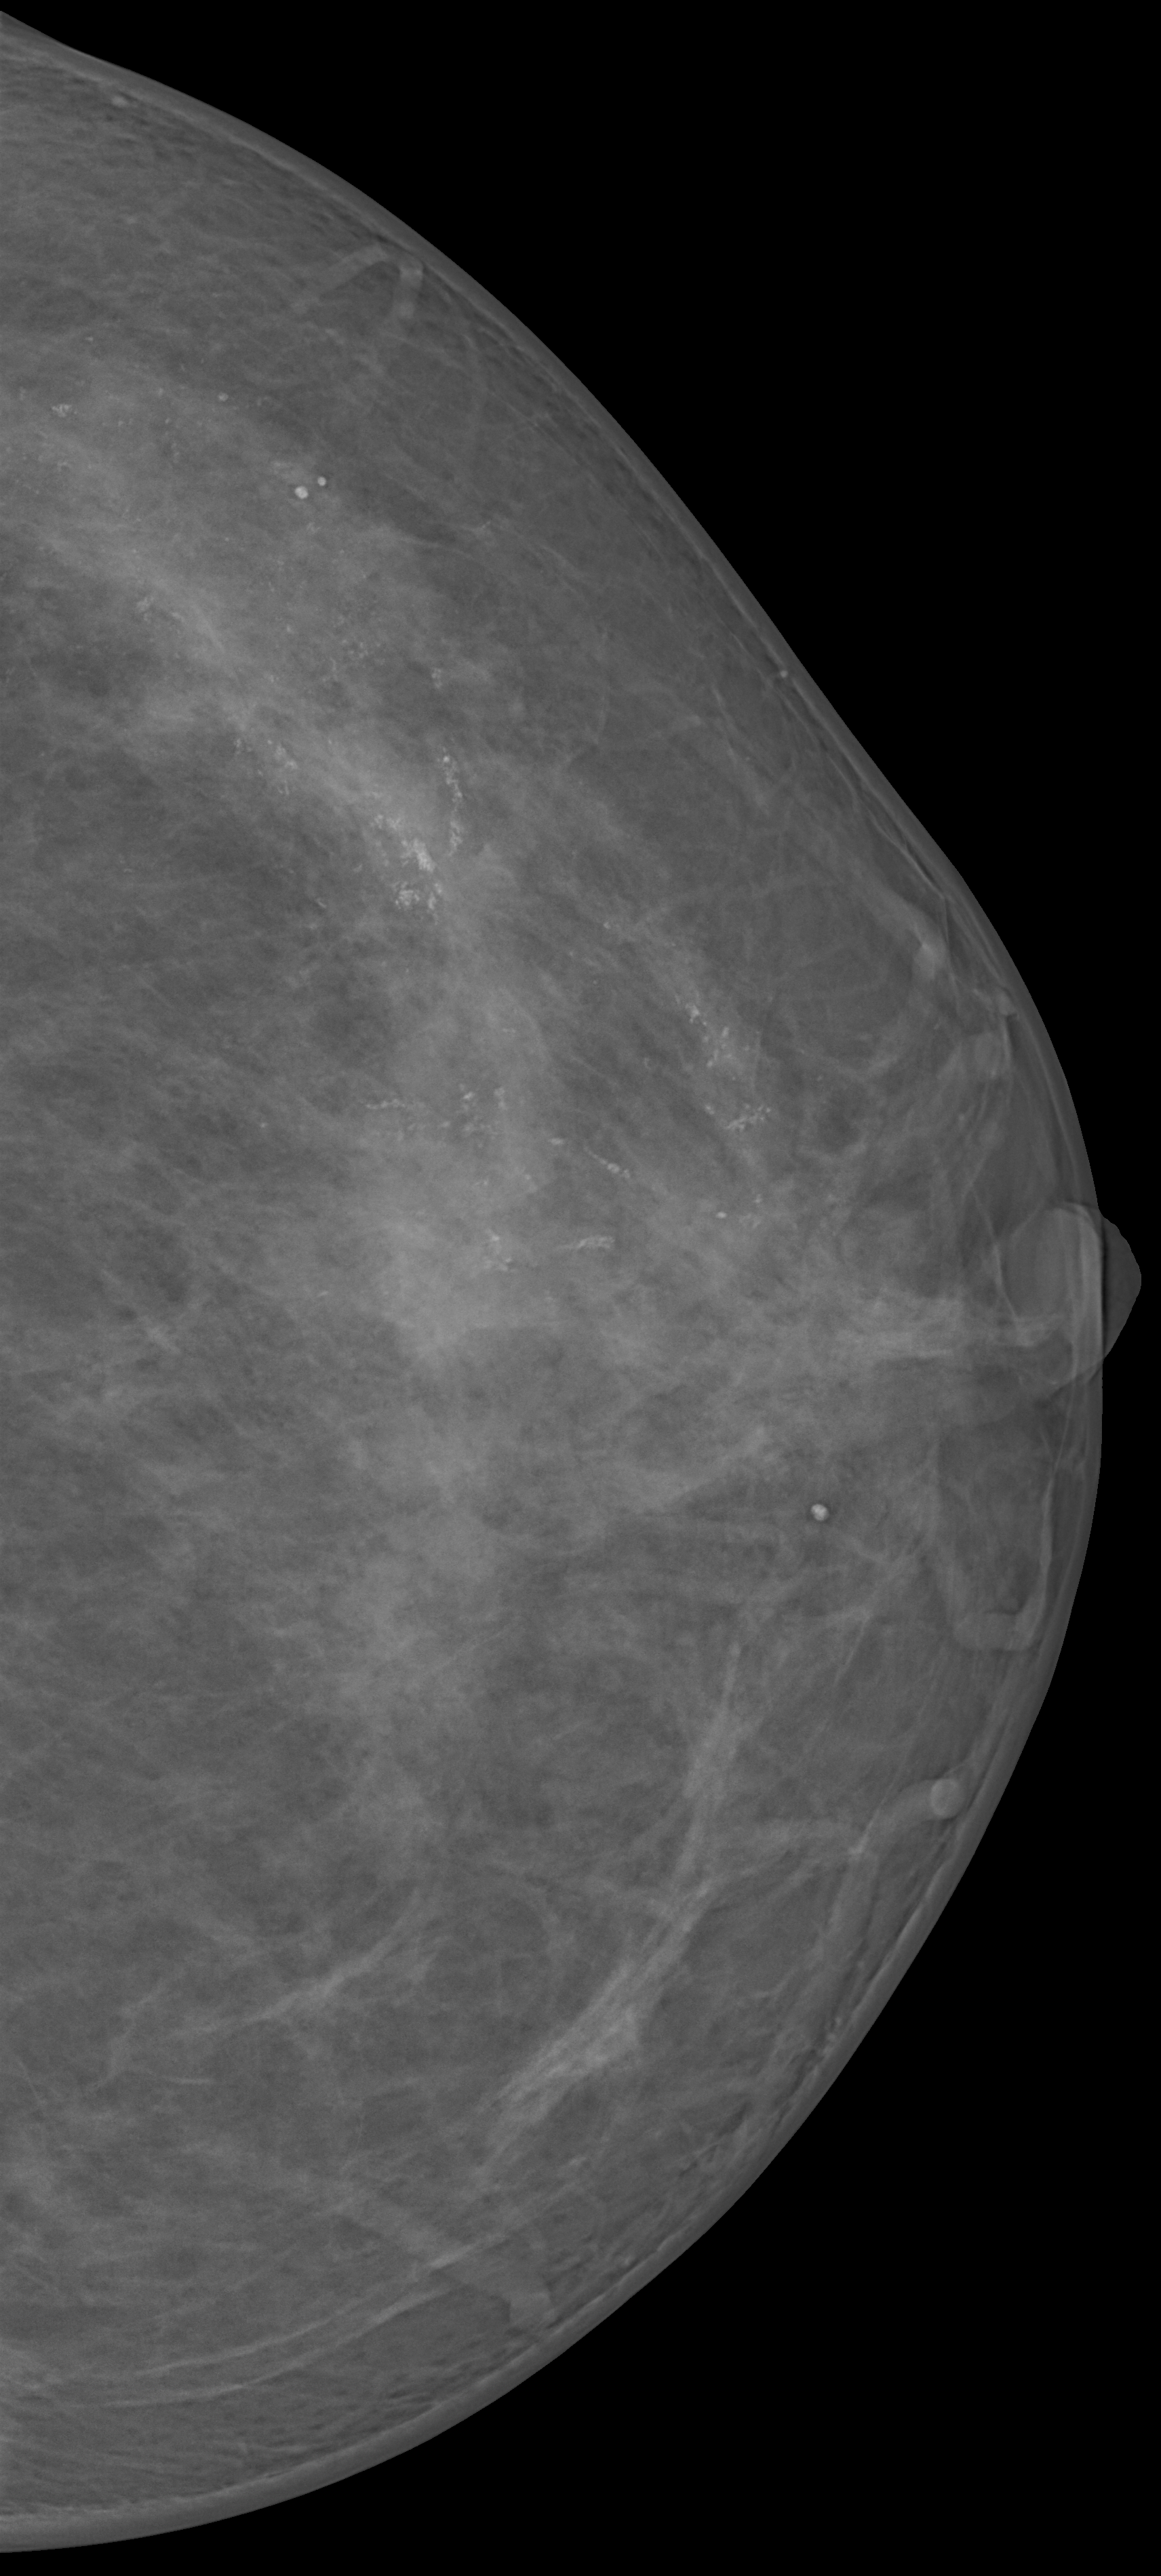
This is the craniocaudal (CC) view of the left breast.
Acquired on a Philips unit.
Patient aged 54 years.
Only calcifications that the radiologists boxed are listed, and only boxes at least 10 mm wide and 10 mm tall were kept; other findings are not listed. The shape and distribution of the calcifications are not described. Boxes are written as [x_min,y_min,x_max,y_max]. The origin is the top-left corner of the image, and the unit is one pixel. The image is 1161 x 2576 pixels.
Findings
In the image, one box marks microcalcifications, at [20,336,923,1348].